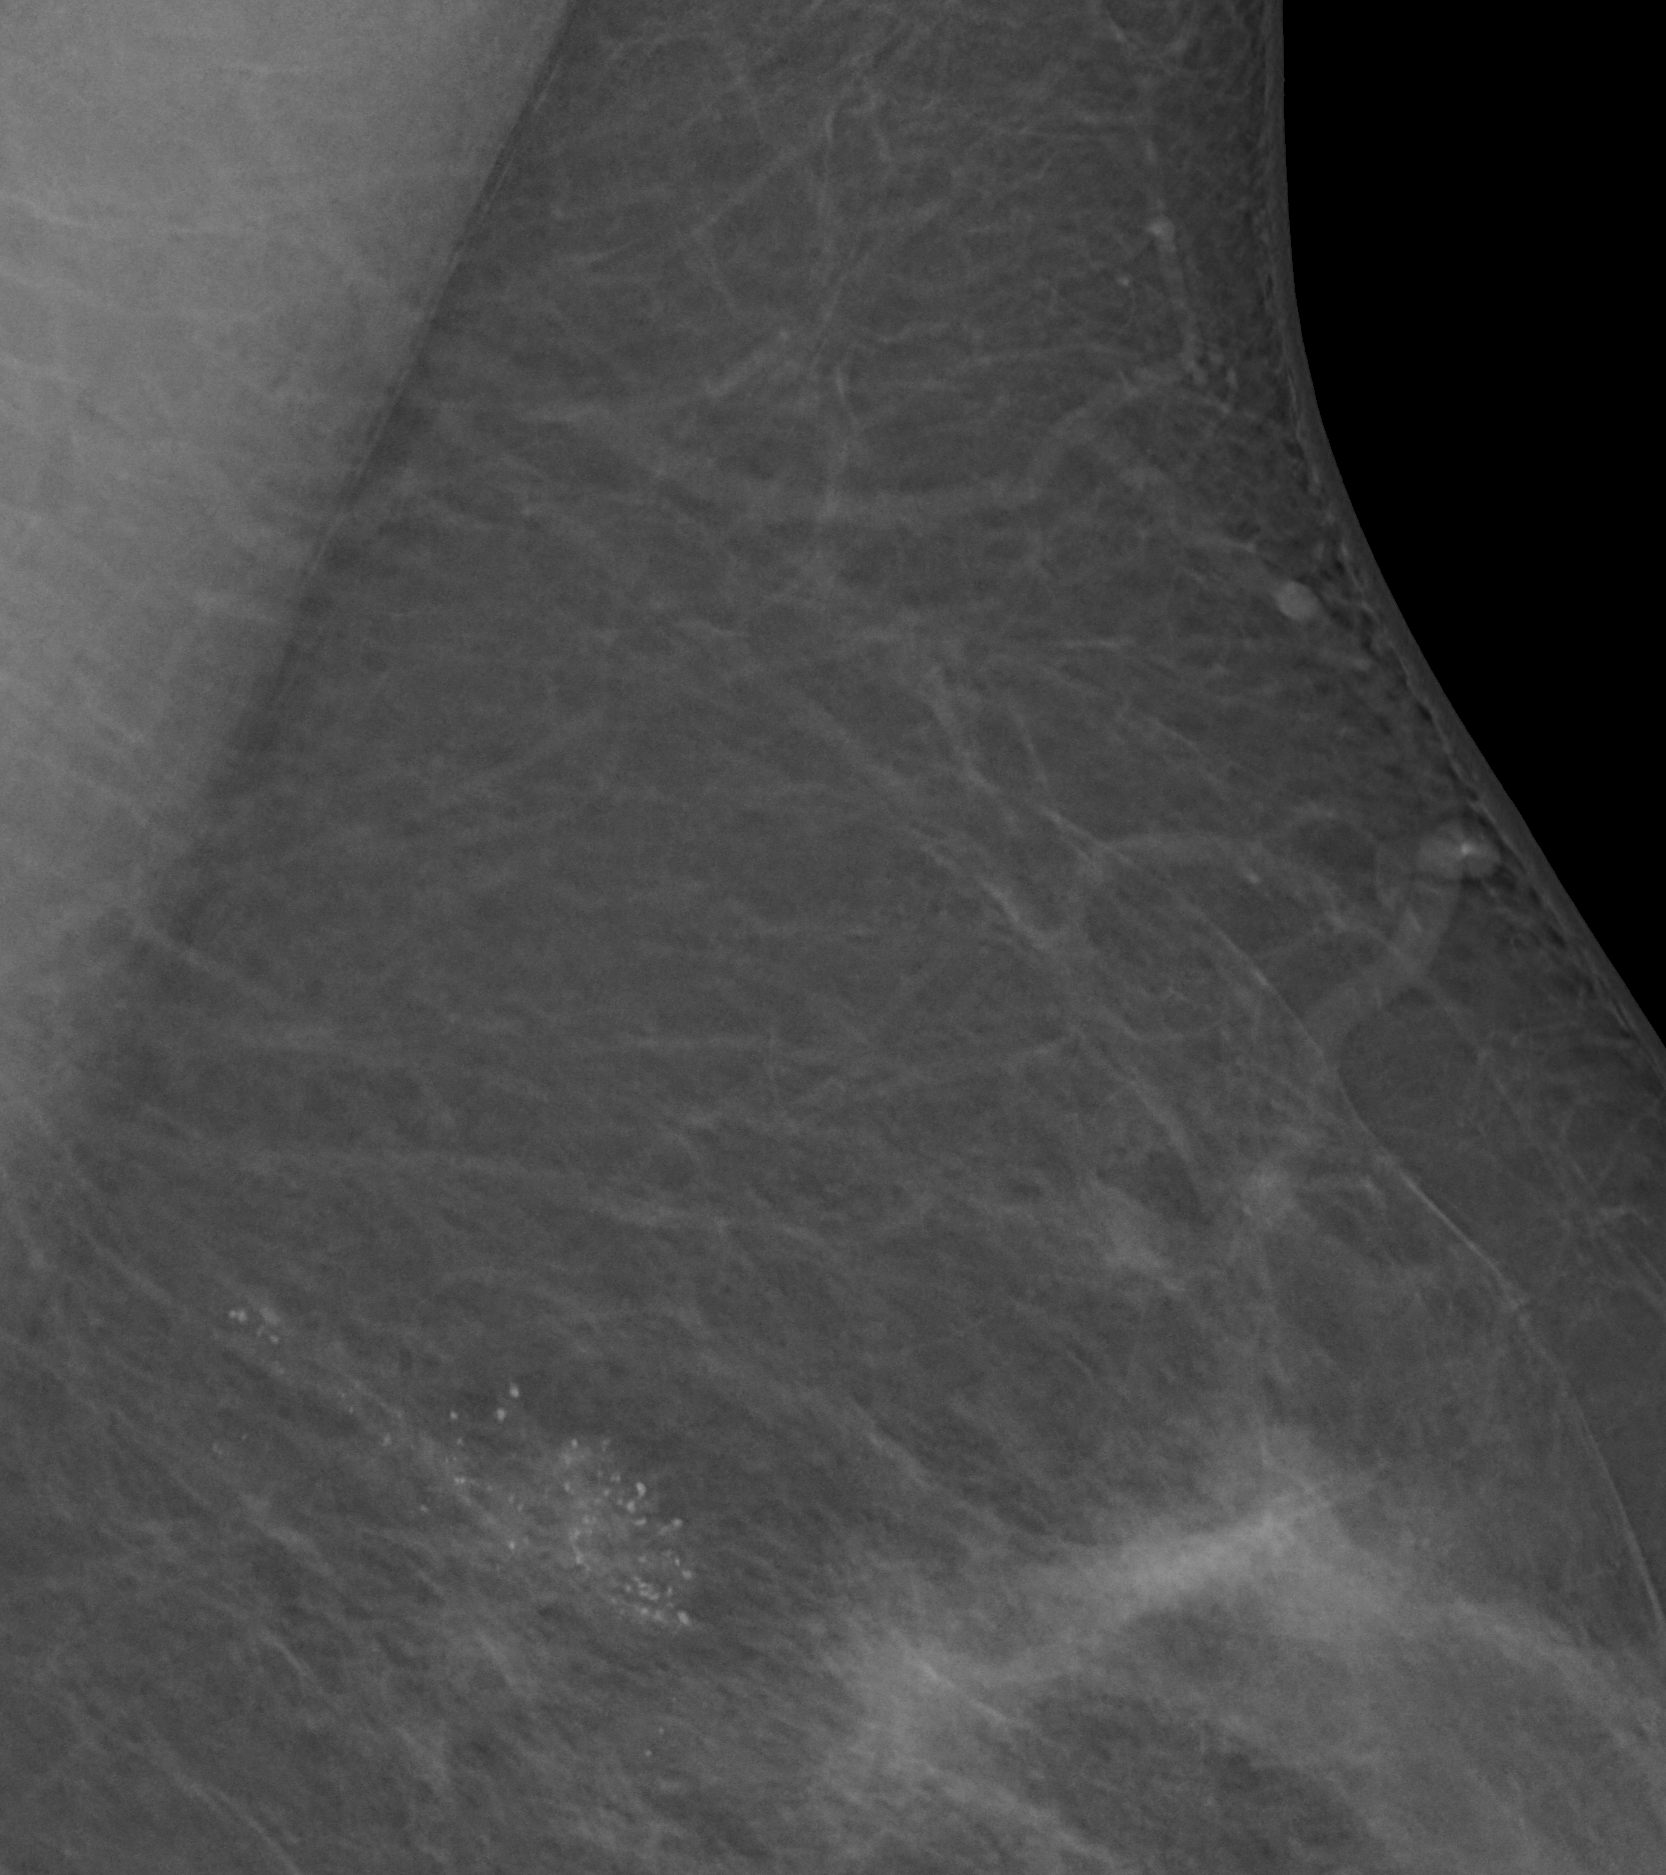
This image is cropped from a mammogram.
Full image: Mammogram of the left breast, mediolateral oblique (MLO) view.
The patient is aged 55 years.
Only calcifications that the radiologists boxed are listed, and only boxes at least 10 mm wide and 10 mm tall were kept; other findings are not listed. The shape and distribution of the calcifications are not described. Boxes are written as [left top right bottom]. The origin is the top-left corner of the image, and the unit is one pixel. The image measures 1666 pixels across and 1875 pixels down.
The radiologists marked microcalcifications: [189 1282 724 1642].